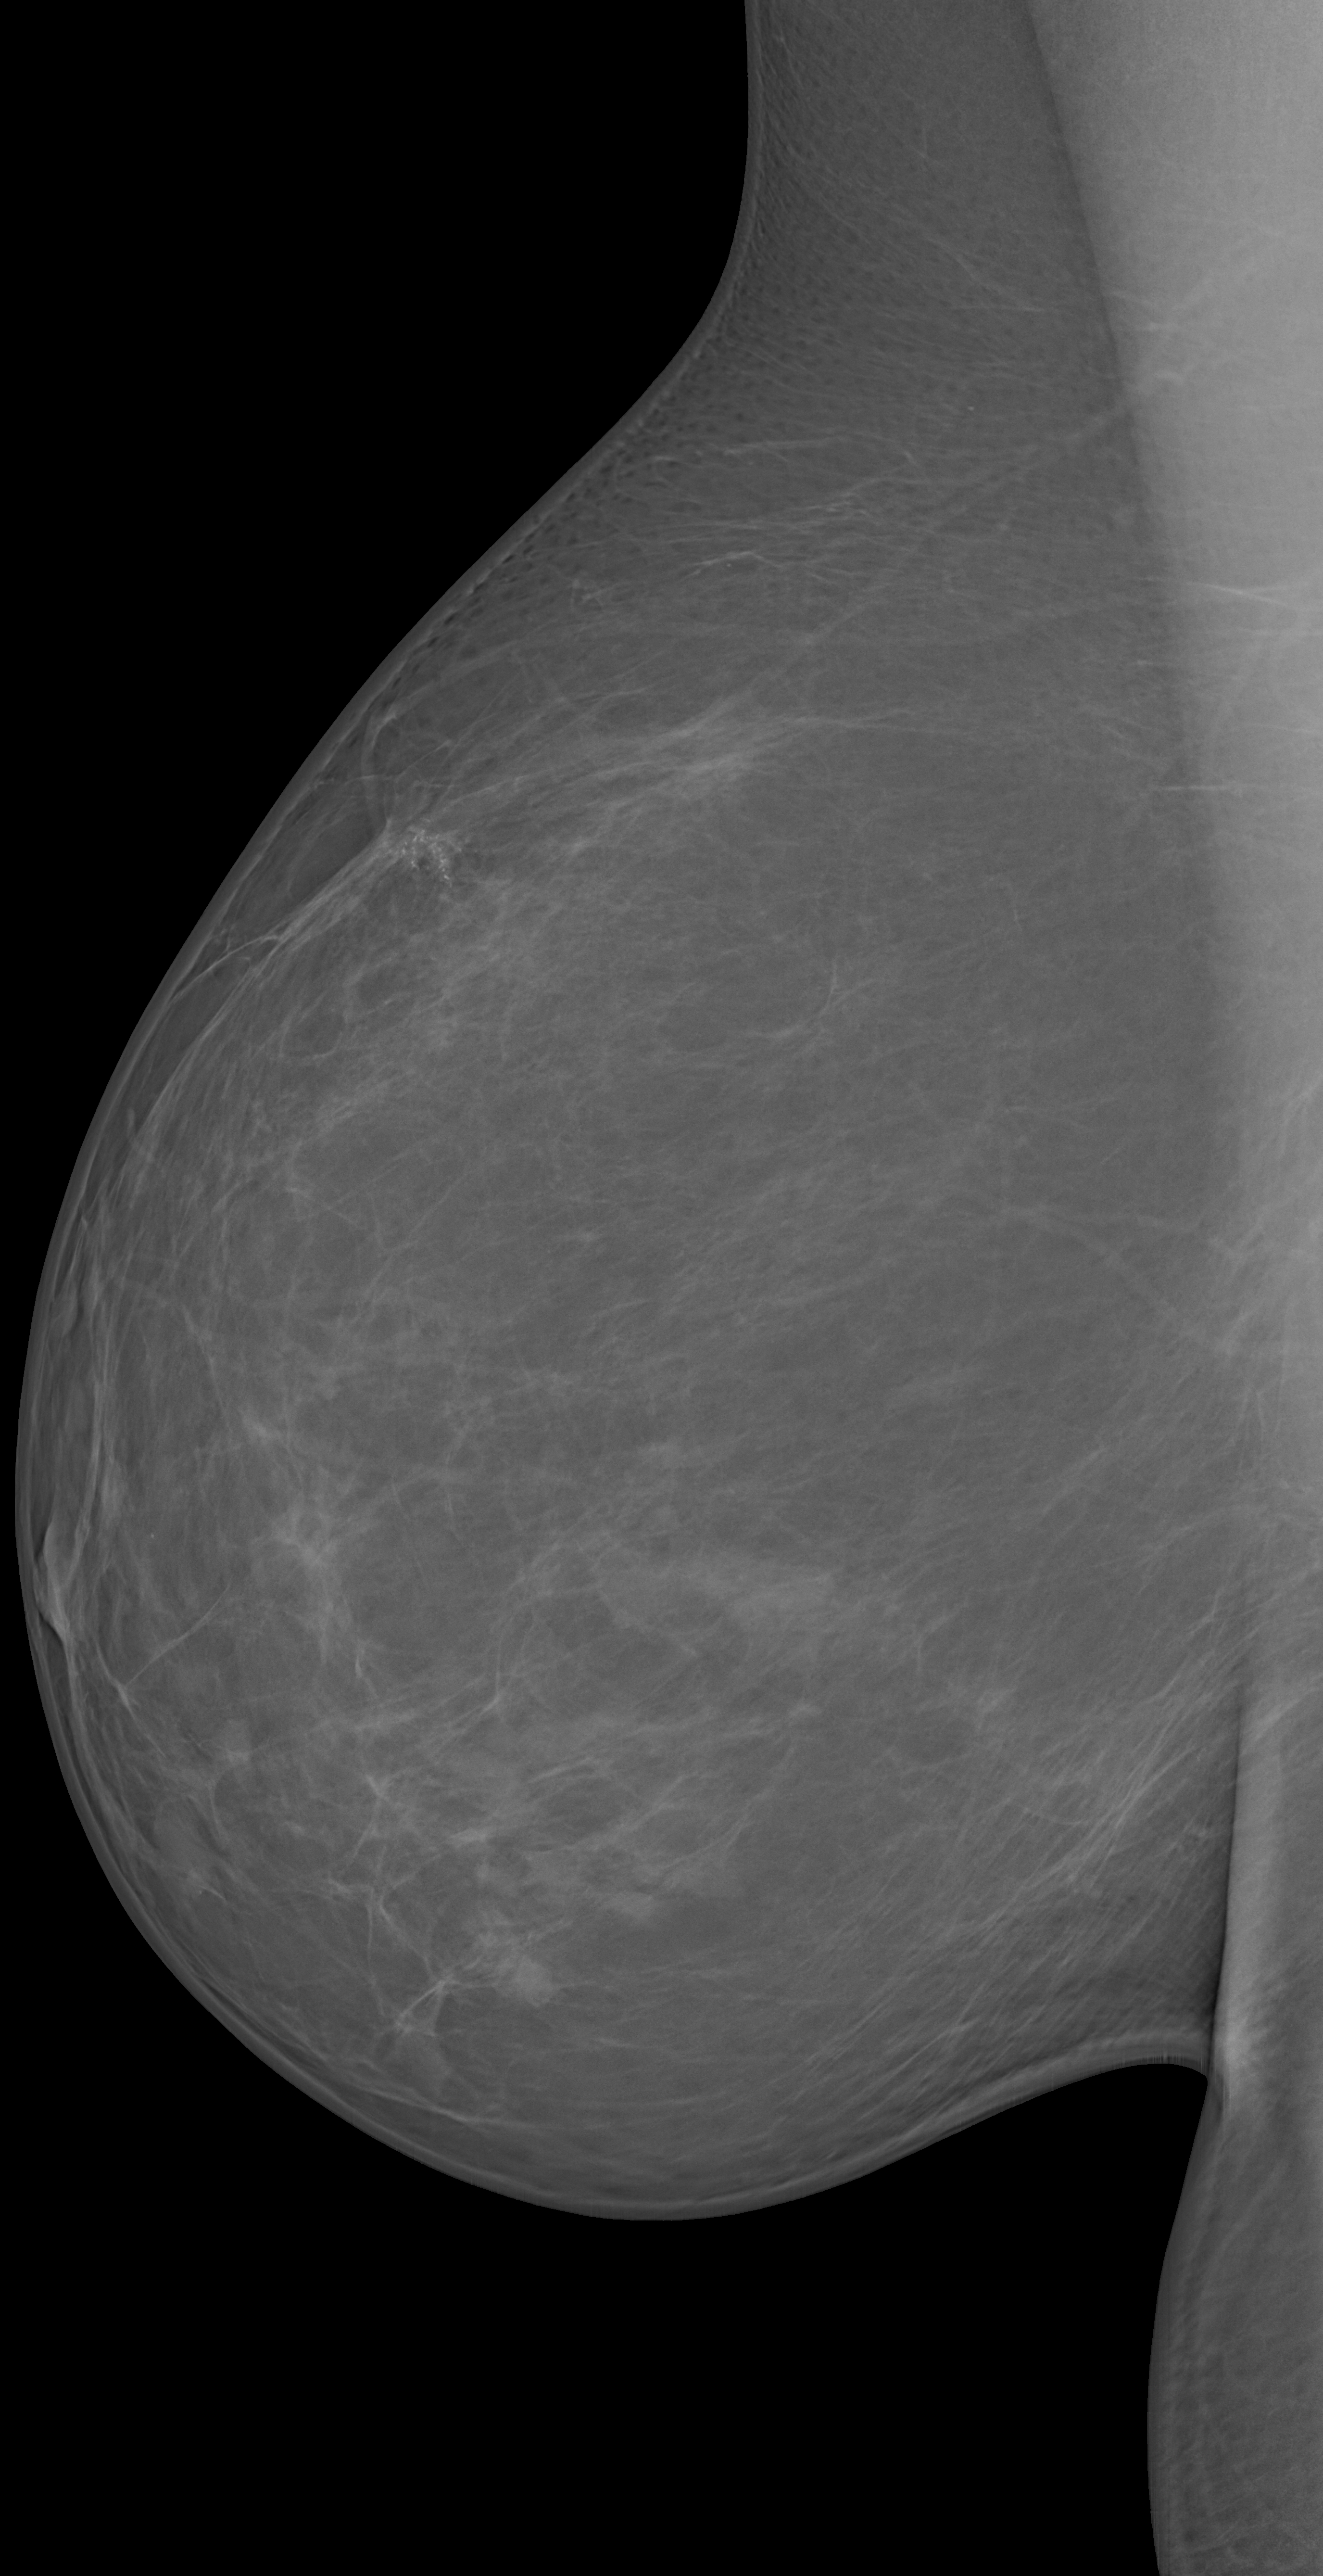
This is the mediolateral oblique (MLO) view of the right breast.
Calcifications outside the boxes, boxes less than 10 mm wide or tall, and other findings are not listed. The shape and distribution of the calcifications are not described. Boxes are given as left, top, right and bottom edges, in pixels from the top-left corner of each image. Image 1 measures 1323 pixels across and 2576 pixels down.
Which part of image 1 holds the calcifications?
Marked in image 1: microcalcifications, at {"left": 358, "top": 799, "right": 483, "bottom": 924}.
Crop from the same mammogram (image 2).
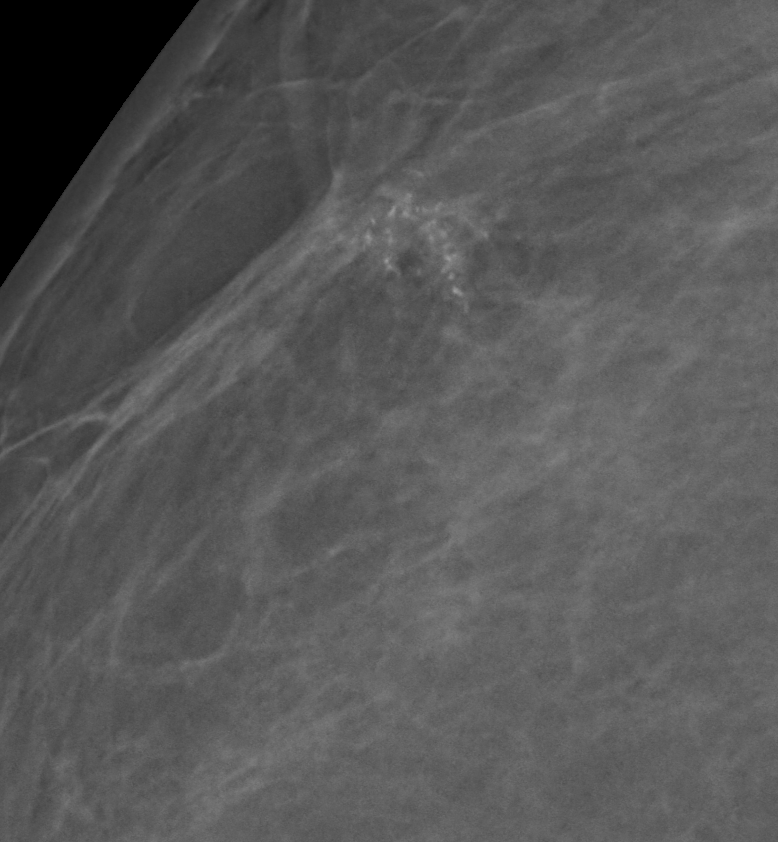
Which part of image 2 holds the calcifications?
In image 2, the box around the marked calcifications lies at {"left": 273, "top": 129, "right": 533, "bottom": 389}.